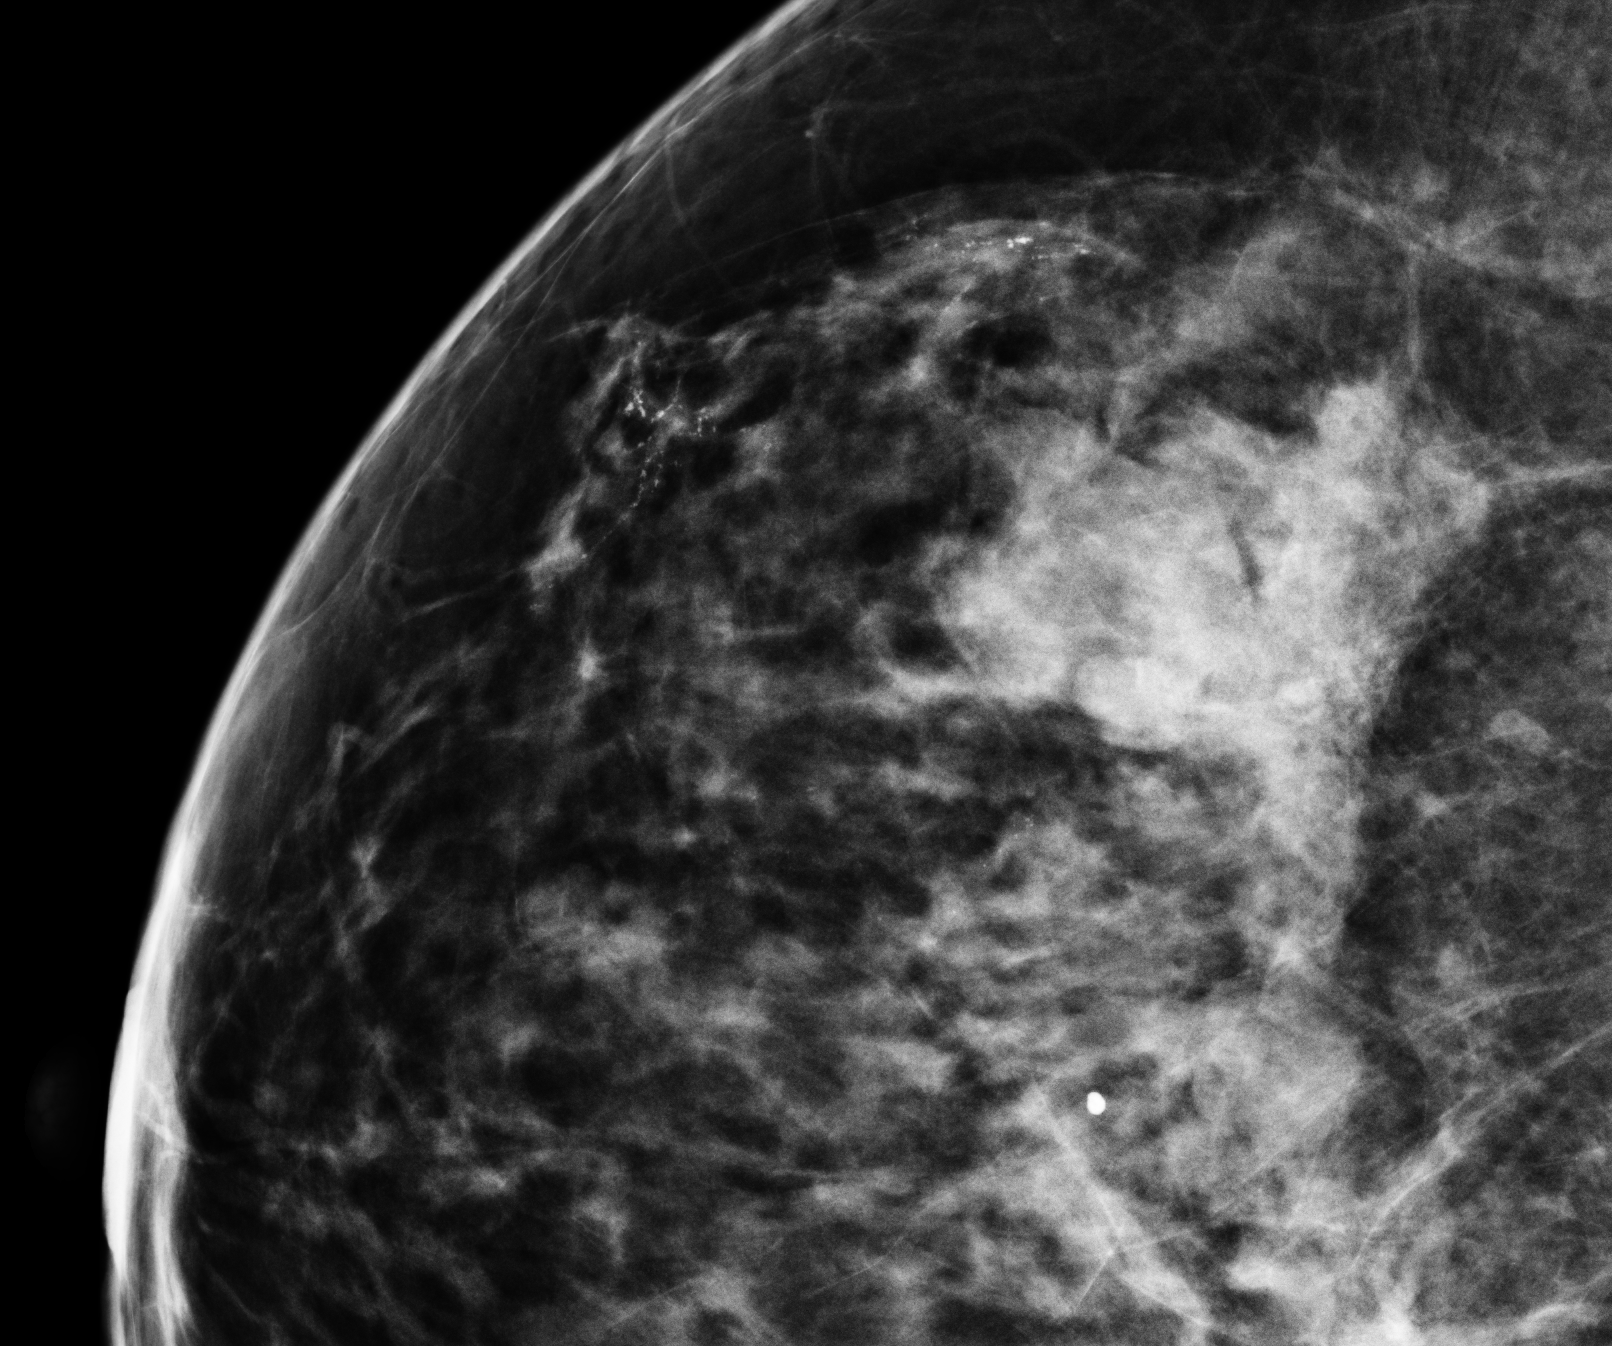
Close-up crop from a mammogram.
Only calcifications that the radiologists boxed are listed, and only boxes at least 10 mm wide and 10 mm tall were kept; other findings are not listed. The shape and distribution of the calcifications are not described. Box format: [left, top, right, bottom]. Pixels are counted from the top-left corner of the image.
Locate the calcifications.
The radiologists marked microcalcifications: [548, 312, 776, 577] and [843, 183, 1111, 362].